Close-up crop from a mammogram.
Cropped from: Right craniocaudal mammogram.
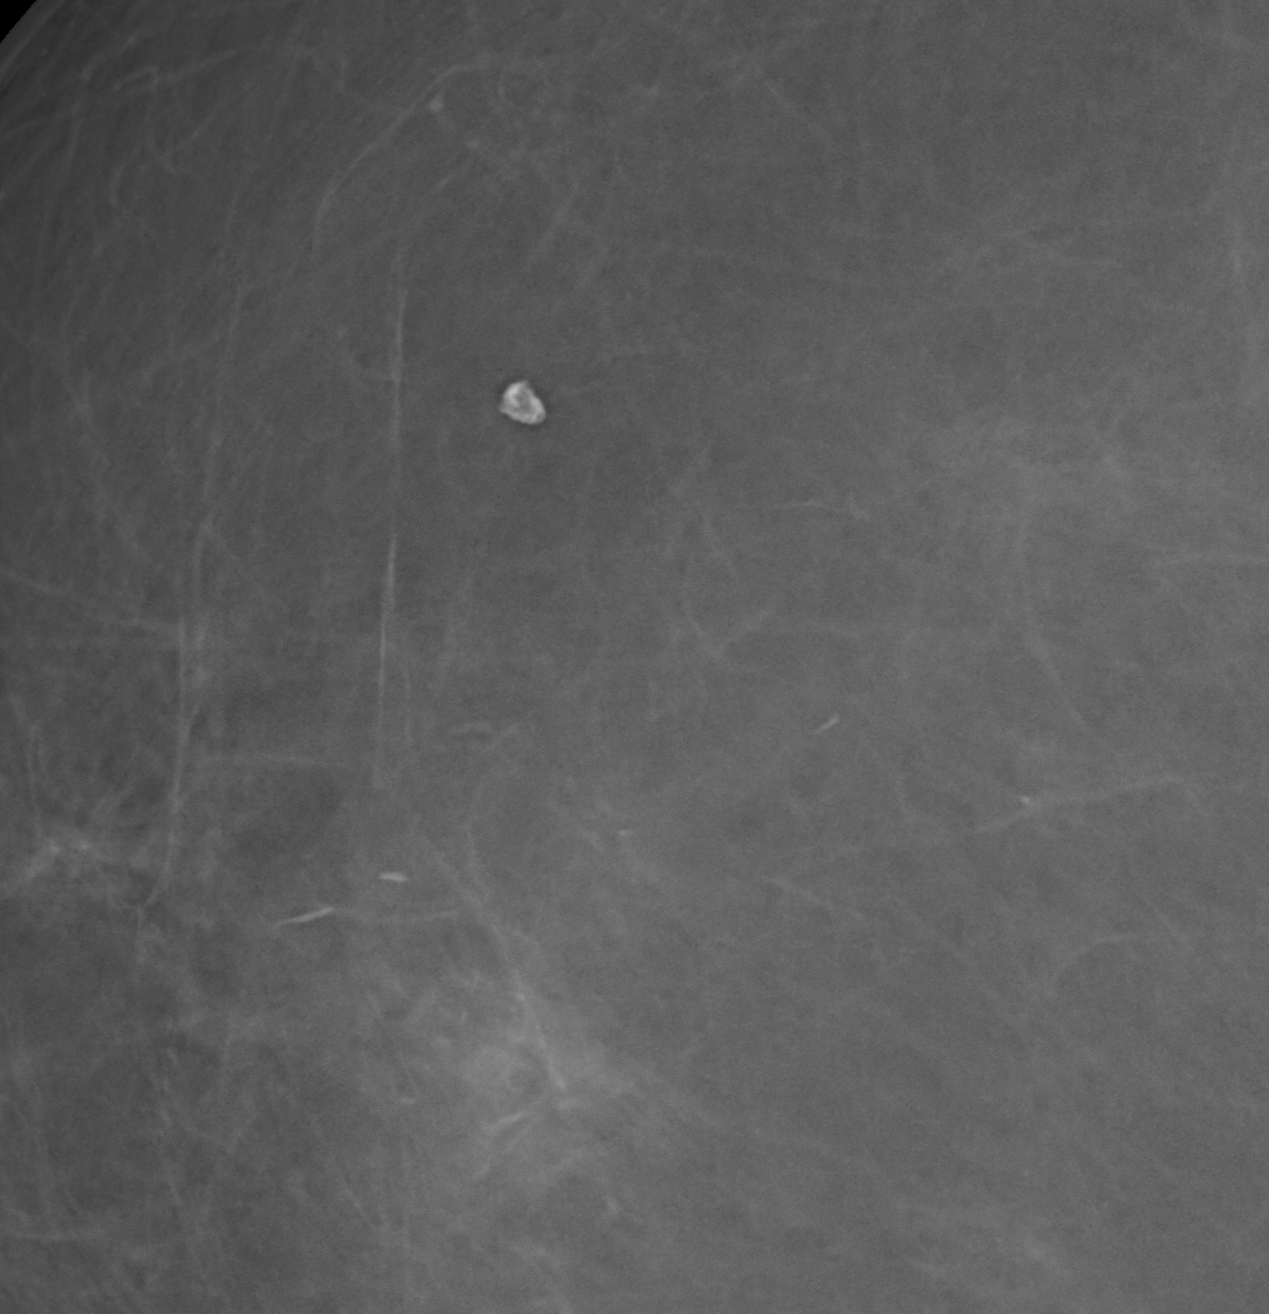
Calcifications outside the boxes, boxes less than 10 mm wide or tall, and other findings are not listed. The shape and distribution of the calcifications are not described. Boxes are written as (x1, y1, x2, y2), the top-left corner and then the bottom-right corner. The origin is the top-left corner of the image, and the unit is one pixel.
Marked calcifications: (367, 959, 627, 1200)